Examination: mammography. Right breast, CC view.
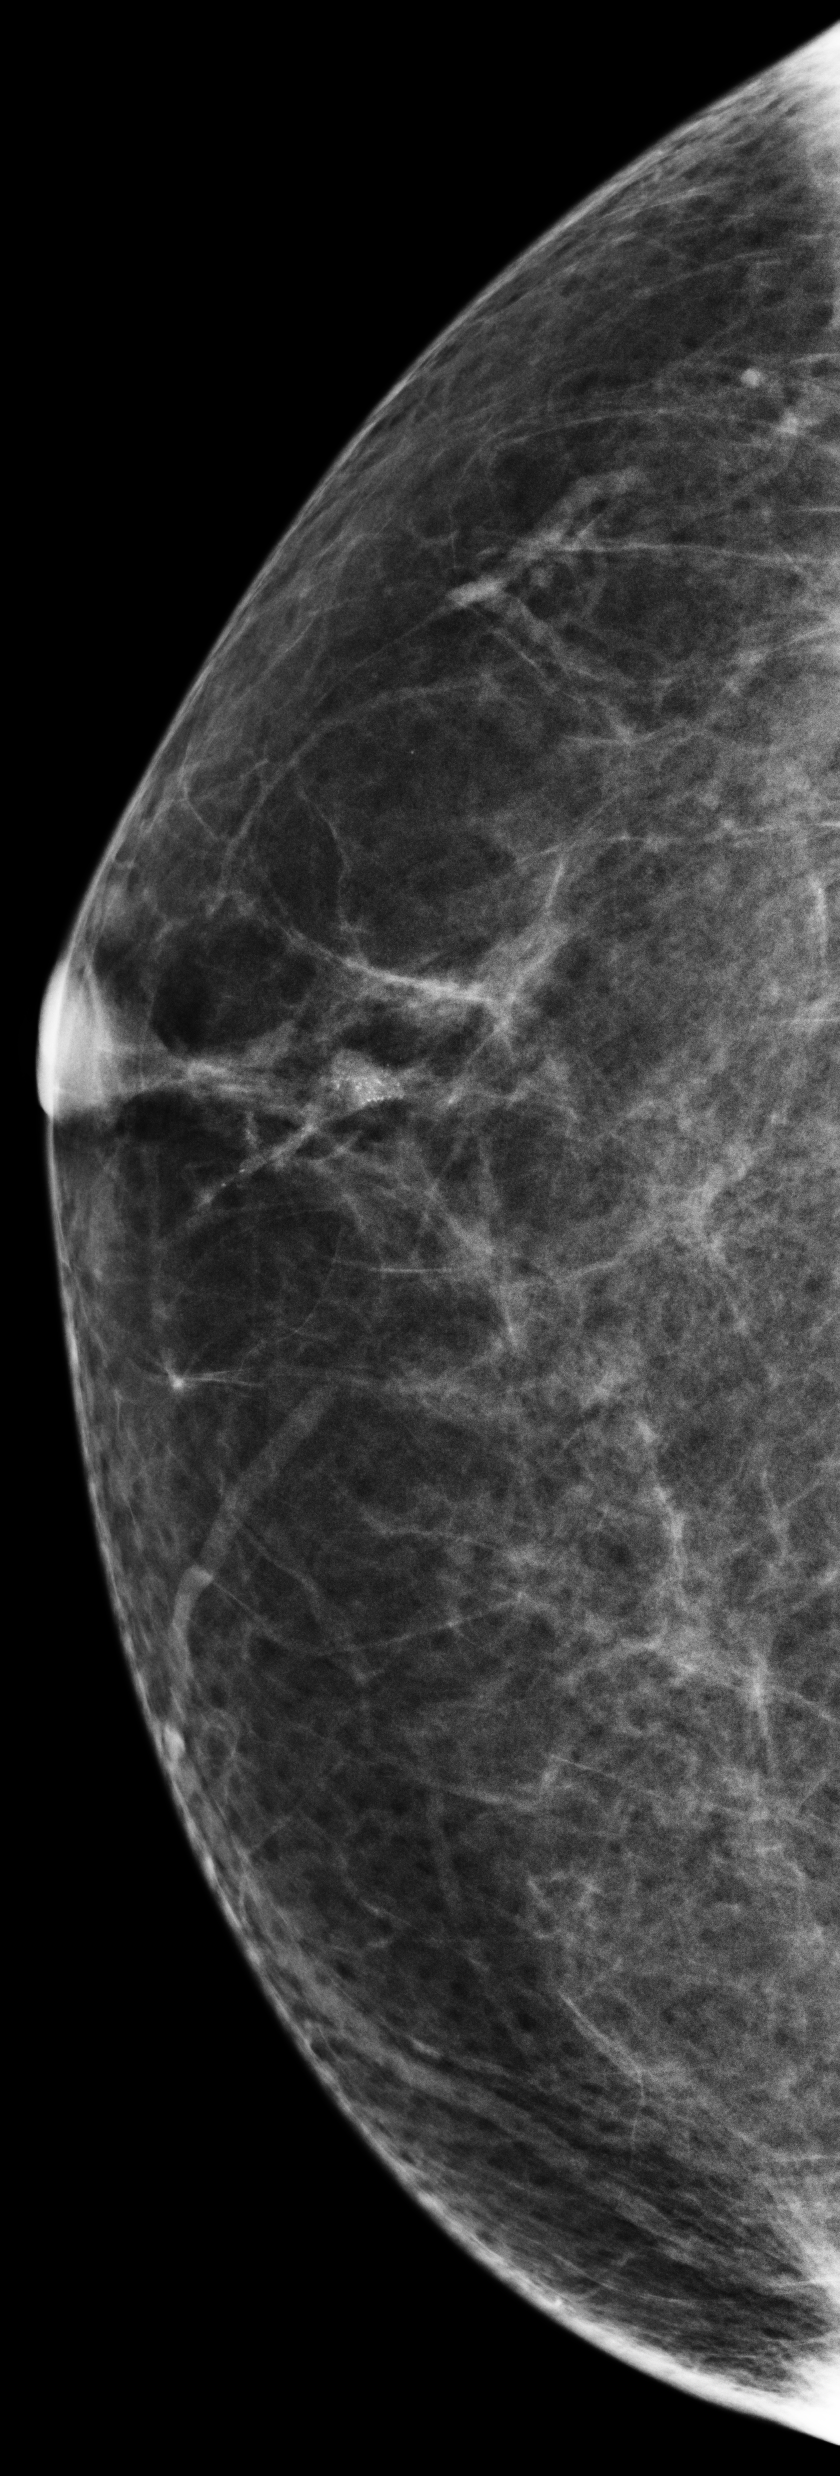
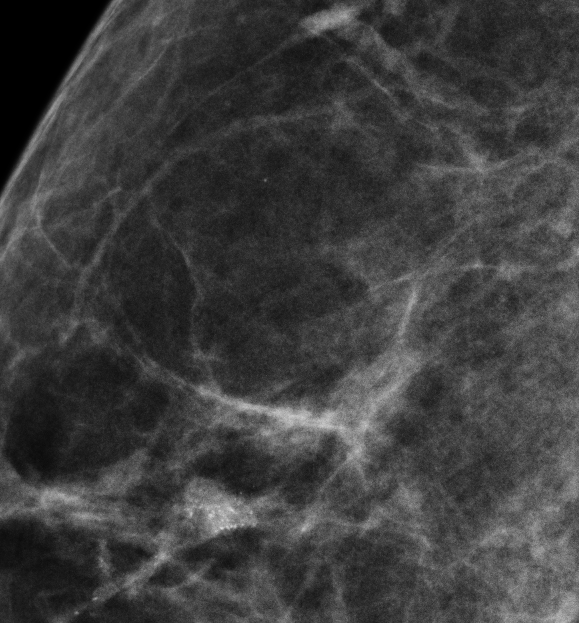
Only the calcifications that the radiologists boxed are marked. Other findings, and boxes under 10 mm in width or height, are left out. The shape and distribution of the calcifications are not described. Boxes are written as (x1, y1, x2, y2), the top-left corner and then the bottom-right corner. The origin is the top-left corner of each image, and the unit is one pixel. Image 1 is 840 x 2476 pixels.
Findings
In image 1, one box marks calcifications, at (236, 998, 445, 1161).
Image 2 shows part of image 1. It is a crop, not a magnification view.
Calcifications are marked in image 2 (one box): (89, 426, 298, 589).